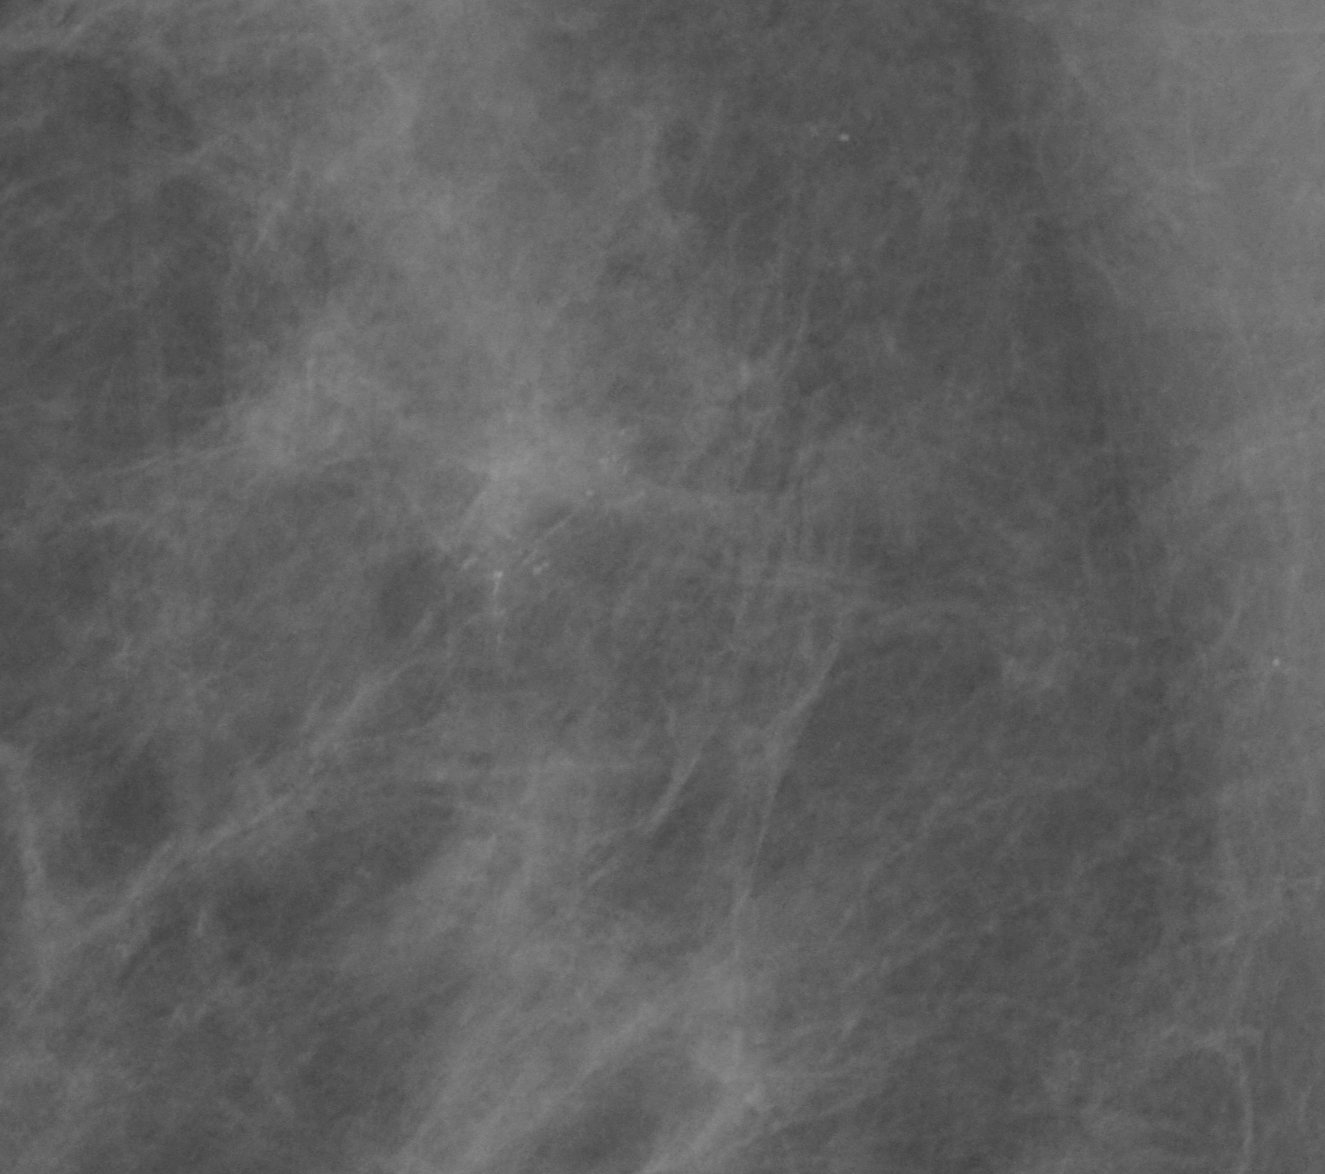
Cropped detail of a digital mammogram.
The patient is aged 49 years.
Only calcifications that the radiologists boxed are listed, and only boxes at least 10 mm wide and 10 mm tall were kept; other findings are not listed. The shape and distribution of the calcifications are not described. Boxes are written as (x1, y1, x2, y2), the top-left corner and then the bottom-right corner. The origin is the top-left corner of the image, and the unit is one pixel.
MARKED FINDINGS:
The radiologists marked microcalcifications: (457, 399, 673, 653).